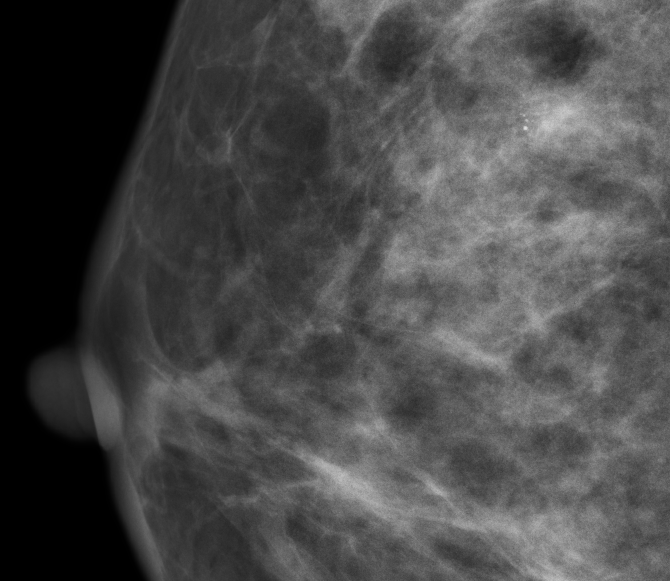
Close-up crop from a mammogram.
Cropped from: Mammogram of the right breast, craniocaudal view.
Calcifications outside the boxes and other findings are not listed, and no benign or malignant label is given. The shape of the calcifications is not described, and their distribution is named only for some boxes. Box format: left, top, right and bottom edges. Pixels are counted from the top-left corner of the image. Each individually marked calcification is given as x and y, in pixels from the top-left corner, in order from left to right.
Marked: microcalcifications, at (left=485, top=82, right=564, bottom=154).
The radiologists marked 3 calcifications individually, at (x=524, y=115), (x=525, y=128), (x=526, y=120).